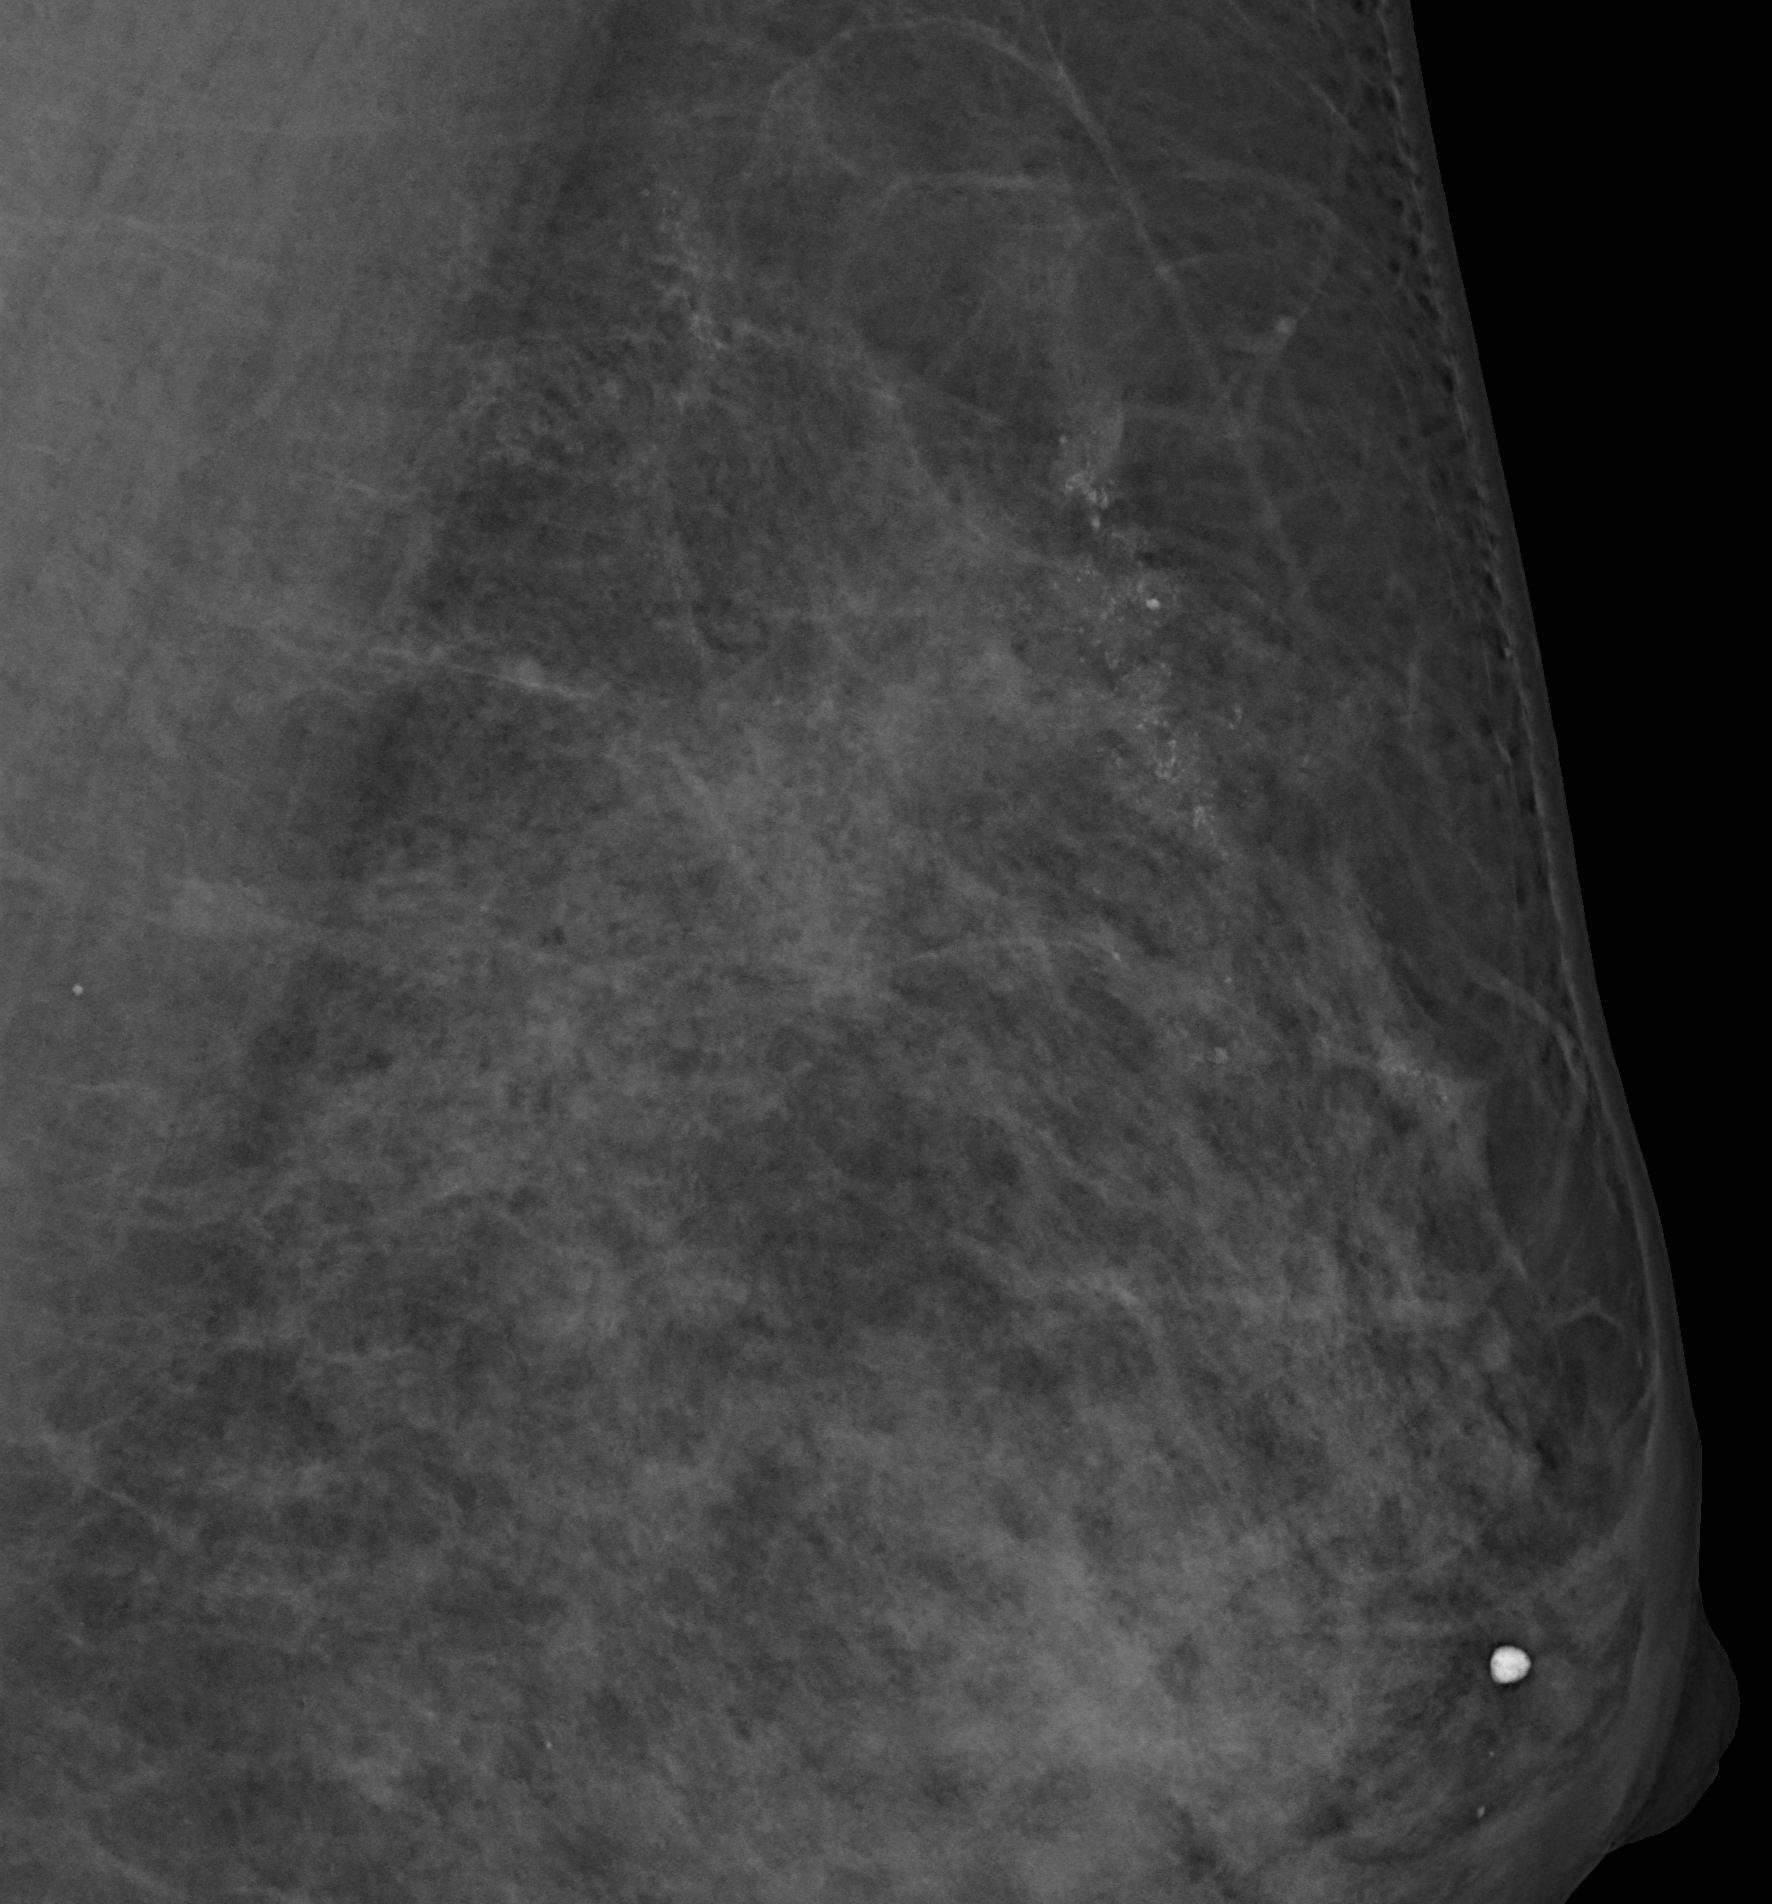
Cropped detail of a digital mammogram.
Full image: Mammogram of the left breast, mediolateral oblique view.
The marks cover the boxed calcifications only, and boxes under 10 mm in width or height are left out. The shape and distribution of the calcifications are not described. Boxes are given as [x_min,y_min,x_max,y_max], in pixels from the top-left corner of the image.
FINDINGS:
Marked: microcalcifications, at [636,185,1459,1162].